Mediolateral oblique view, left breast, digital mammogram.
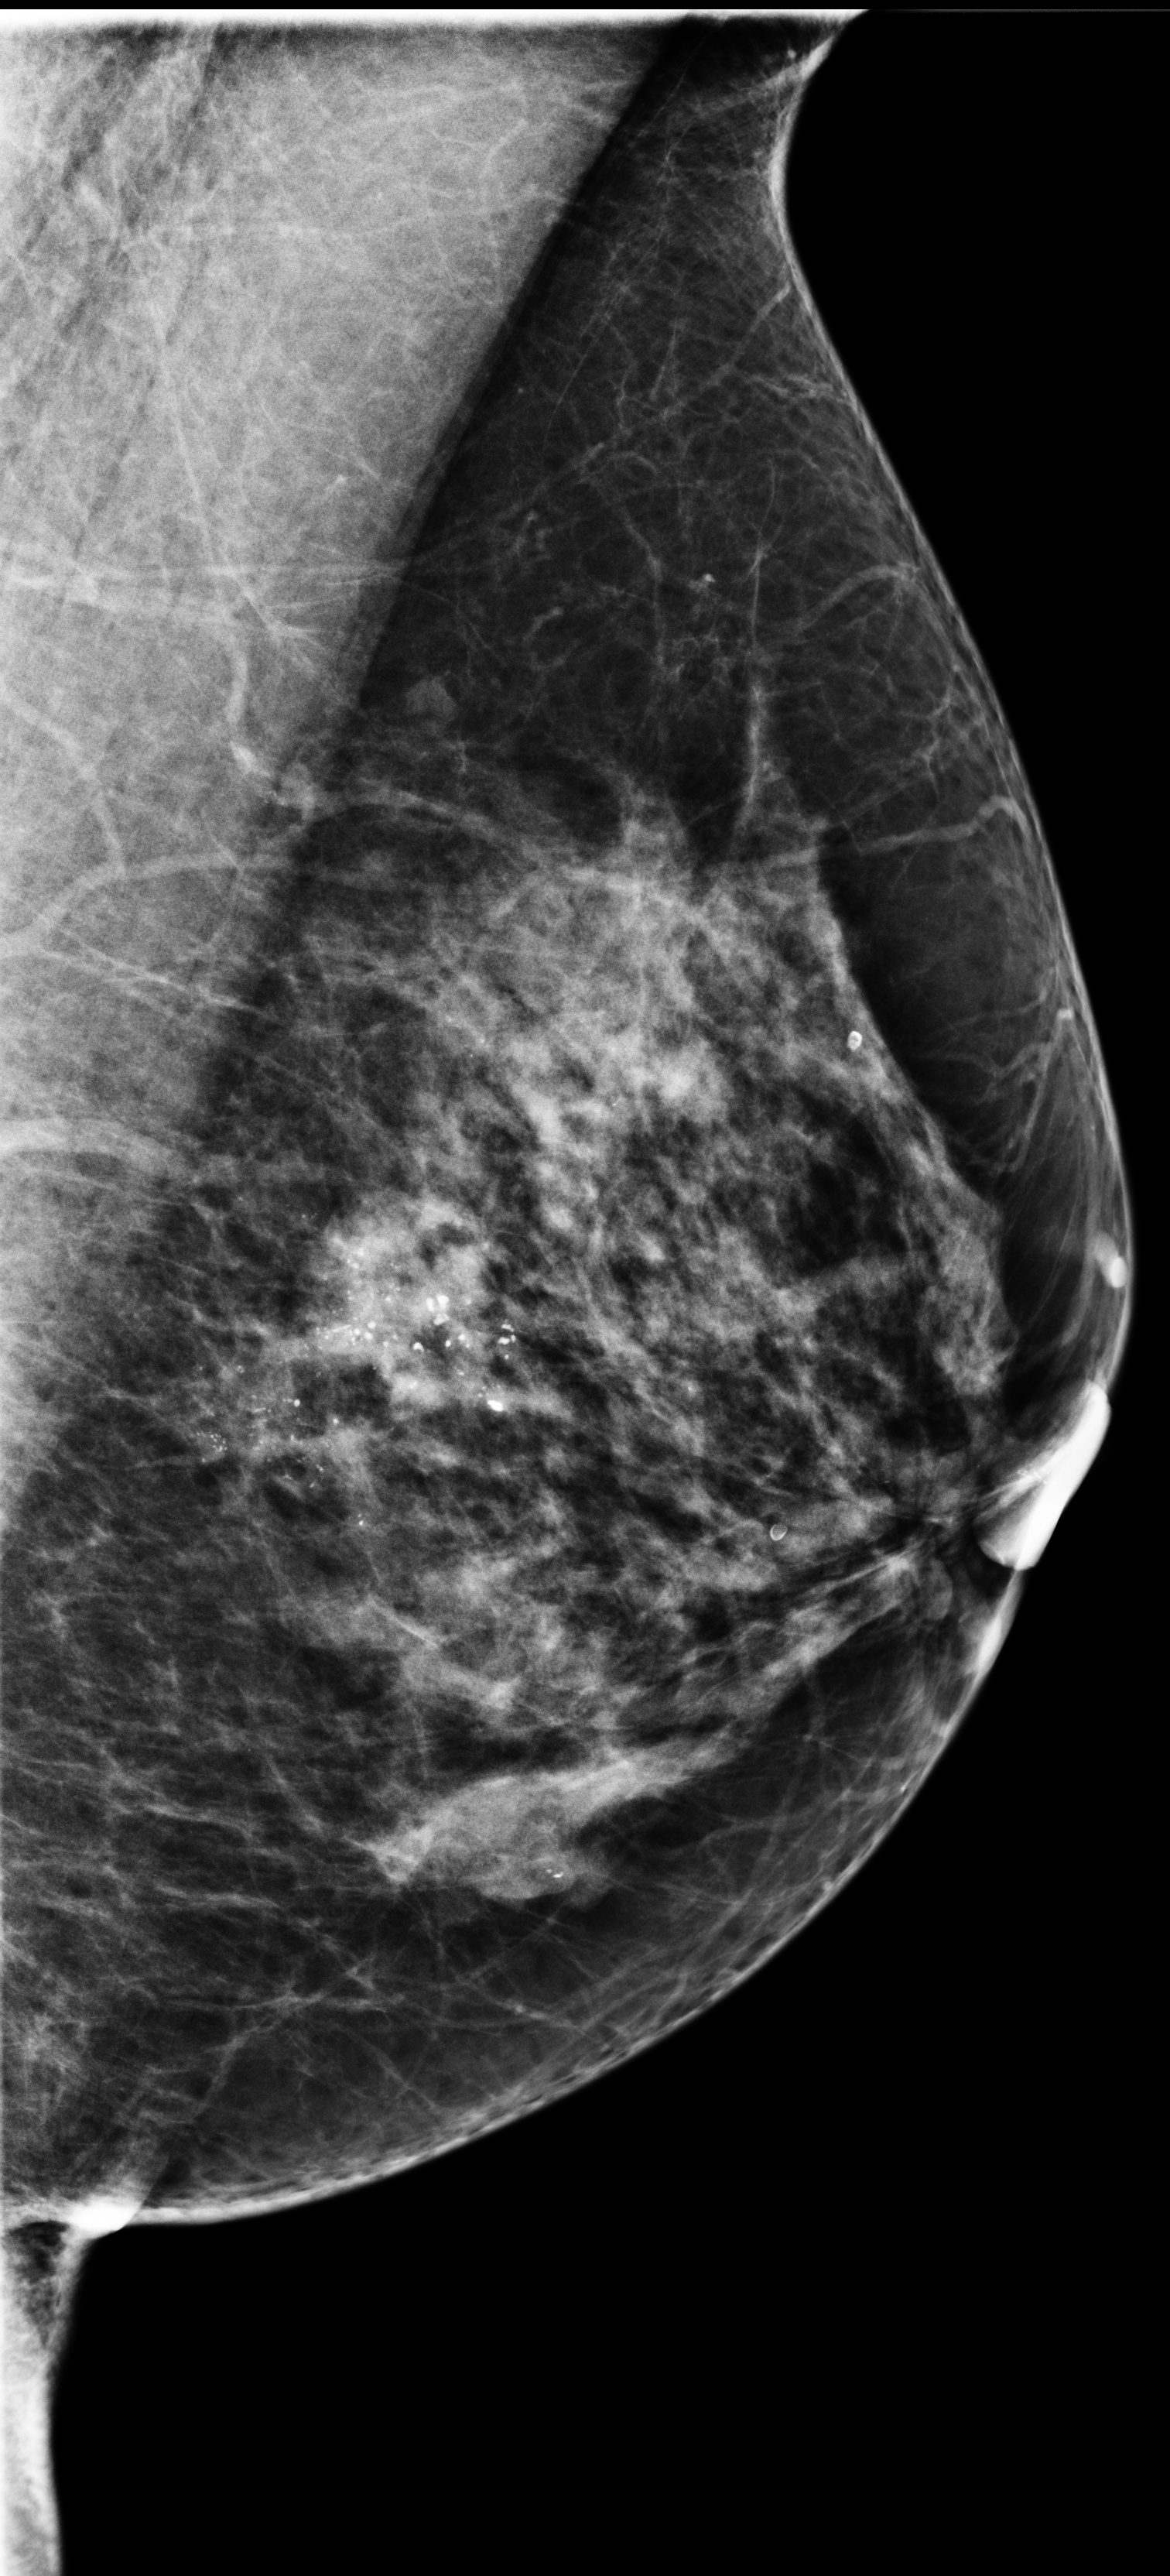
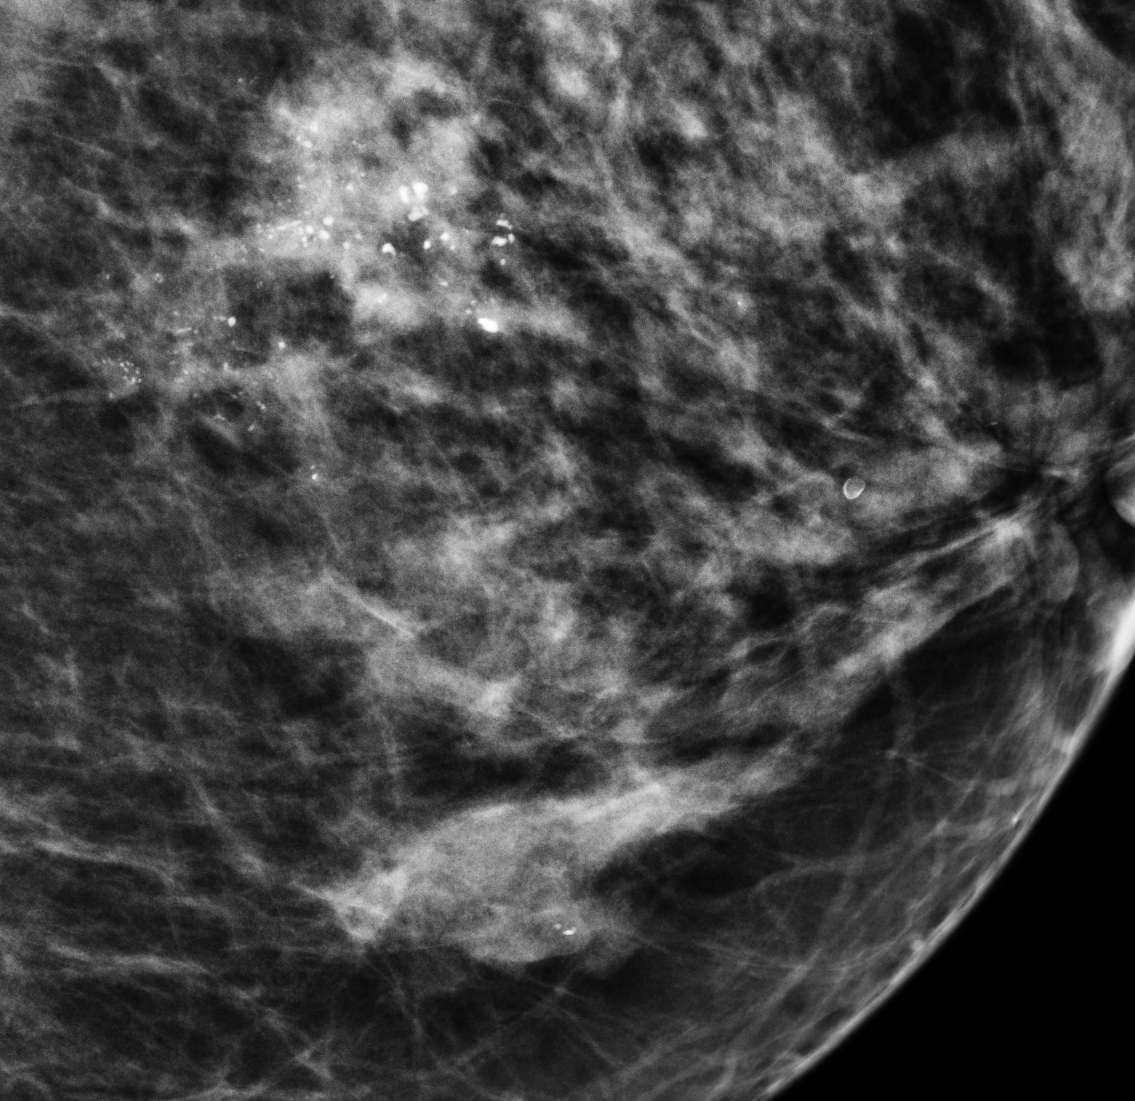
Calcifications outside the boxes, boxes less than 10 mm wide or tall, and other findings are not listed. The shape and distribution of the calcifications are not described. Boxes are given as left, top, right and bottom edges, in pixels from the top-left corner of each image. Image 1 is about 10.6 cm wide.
Marked calcifications in image 1: (left=175, top=1235, right=538, bottom=1548)
Box size (width x height): about 33 x 28 mm
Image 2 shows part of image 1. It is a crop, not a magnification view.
Marked calcifications in image 2: (left=74, top=104, right=543, bottom=509)